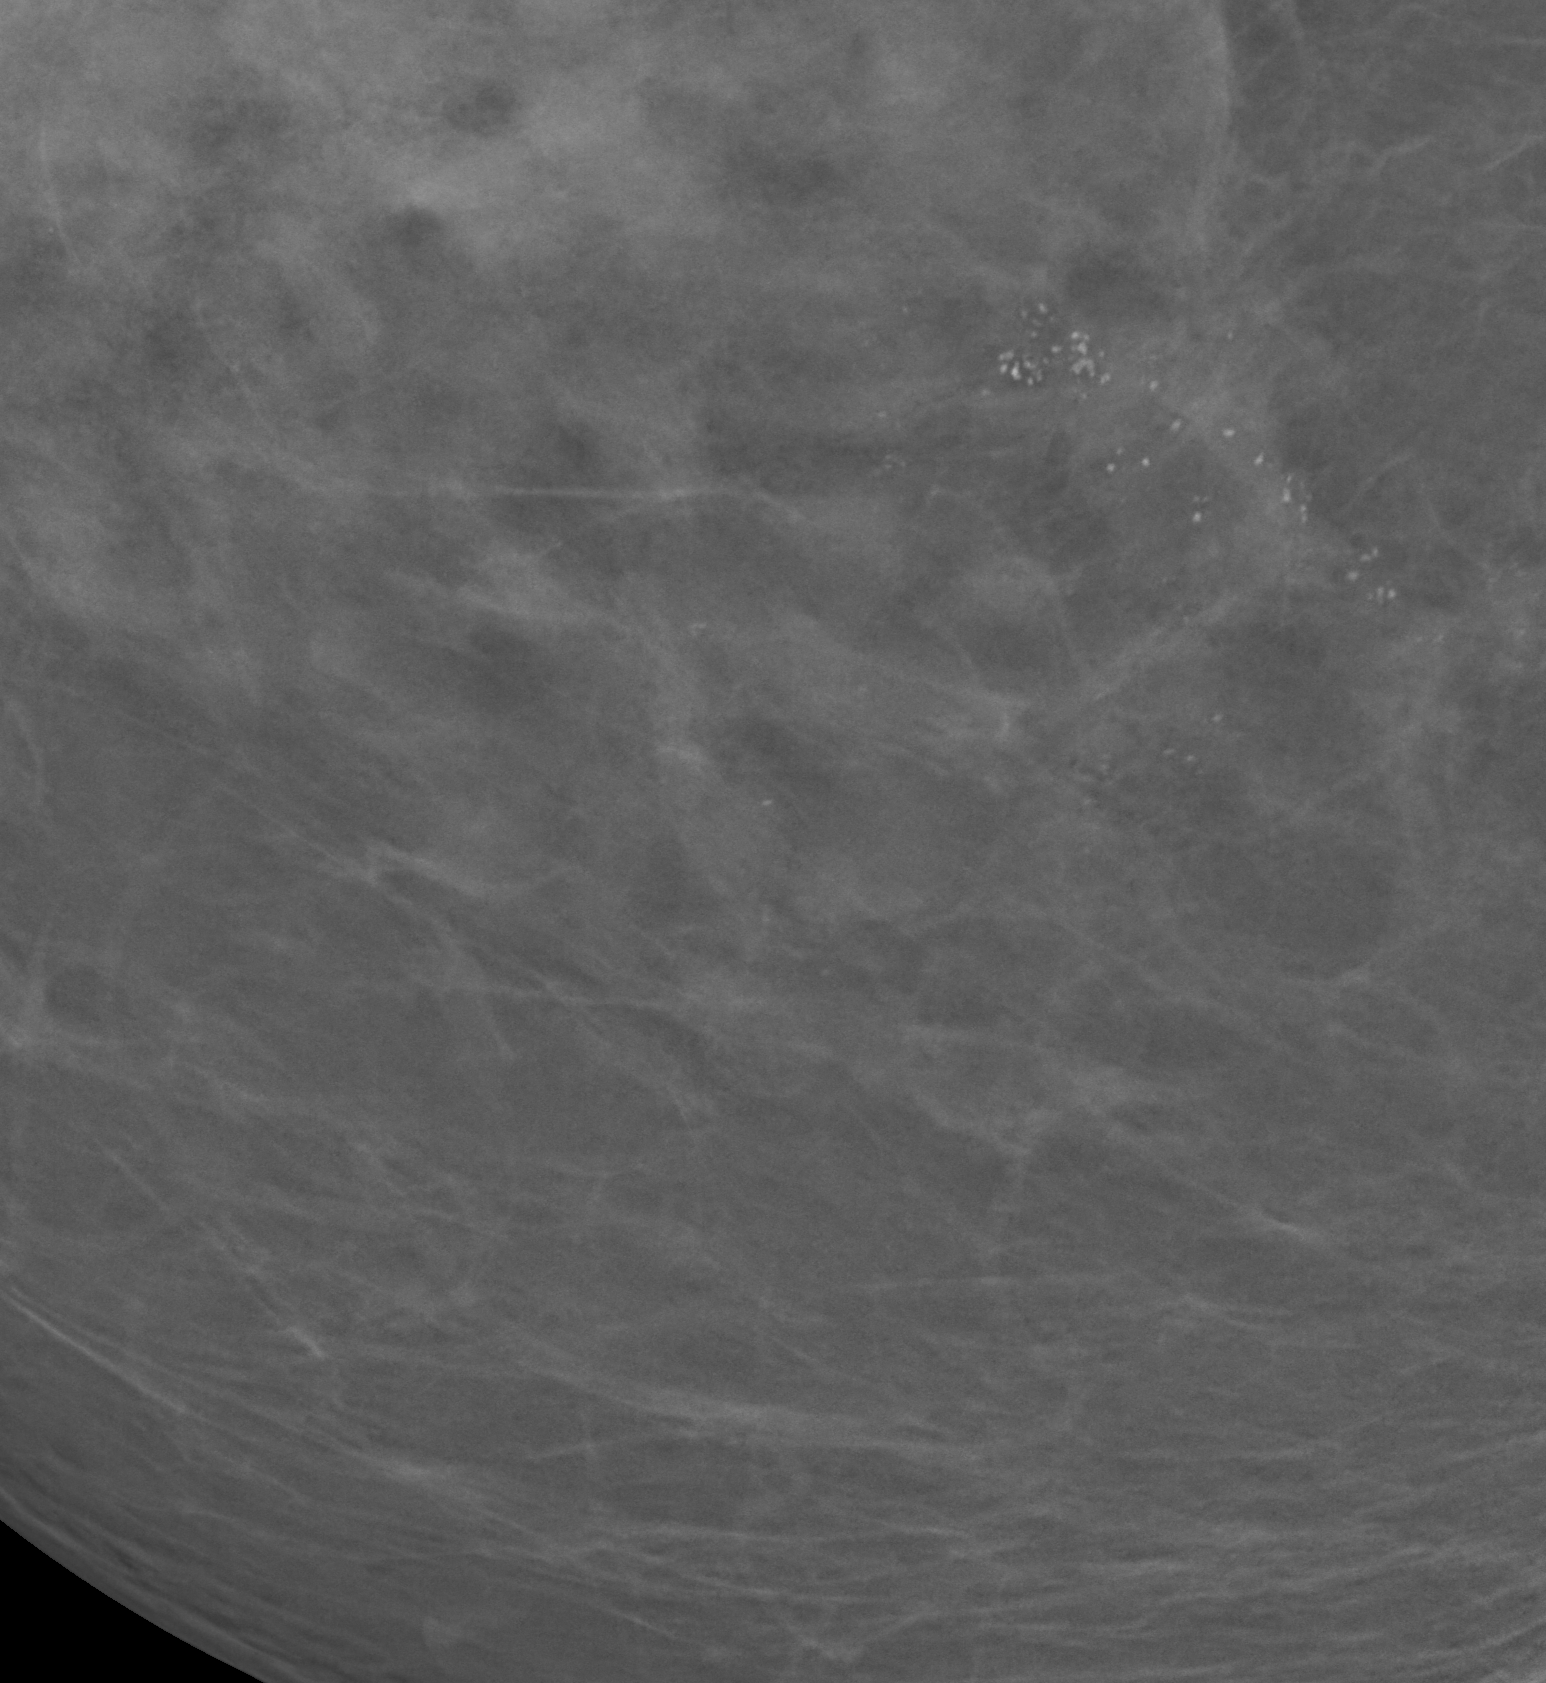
Part of a mammogram, cropped from the full view.
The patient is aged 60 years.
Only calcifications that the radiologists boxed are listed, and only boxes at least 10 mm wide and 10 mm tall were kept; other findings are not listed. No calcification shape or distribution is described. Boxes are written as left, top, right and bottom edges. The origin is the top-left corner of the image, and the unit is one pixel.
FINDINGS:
Marked: microcalcifications, at {"left": 918, "top": 276, "right": 1492, "bottom": 785}.